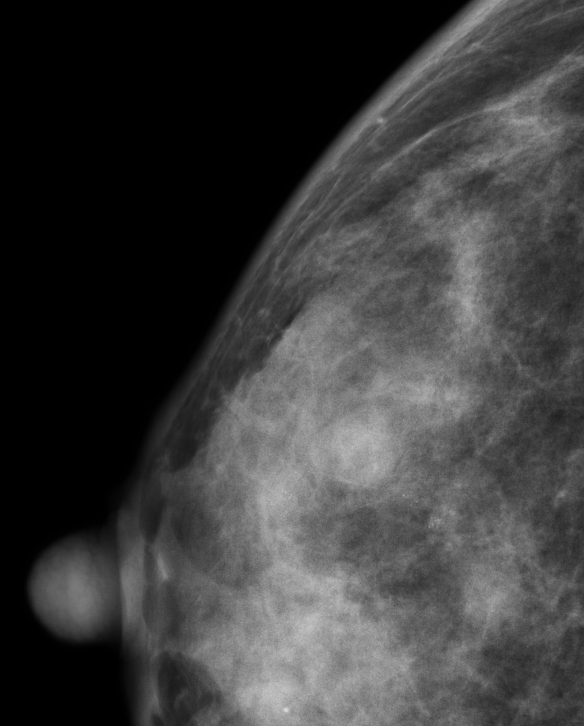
Close-up crop from a mammogram.
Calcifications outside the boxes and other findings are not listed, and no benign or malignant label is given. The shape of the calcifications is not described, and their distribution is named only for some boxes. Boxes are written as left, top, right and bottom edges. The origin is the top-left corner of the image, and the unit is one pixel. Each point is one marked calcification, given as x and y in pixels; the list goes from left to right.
Marked: microcalcifications, at (left=386, top=474, right=482, bottom=557).
The radiologists marked 9 calcifications individually, at (x=403, y=495), (x=408, y=509), (x=411, y=492), (x=411, y=505), (x=416, y=501), (x=419, y=516), (x=432, y=524), (x=438, y=520), (x=469, y=536).